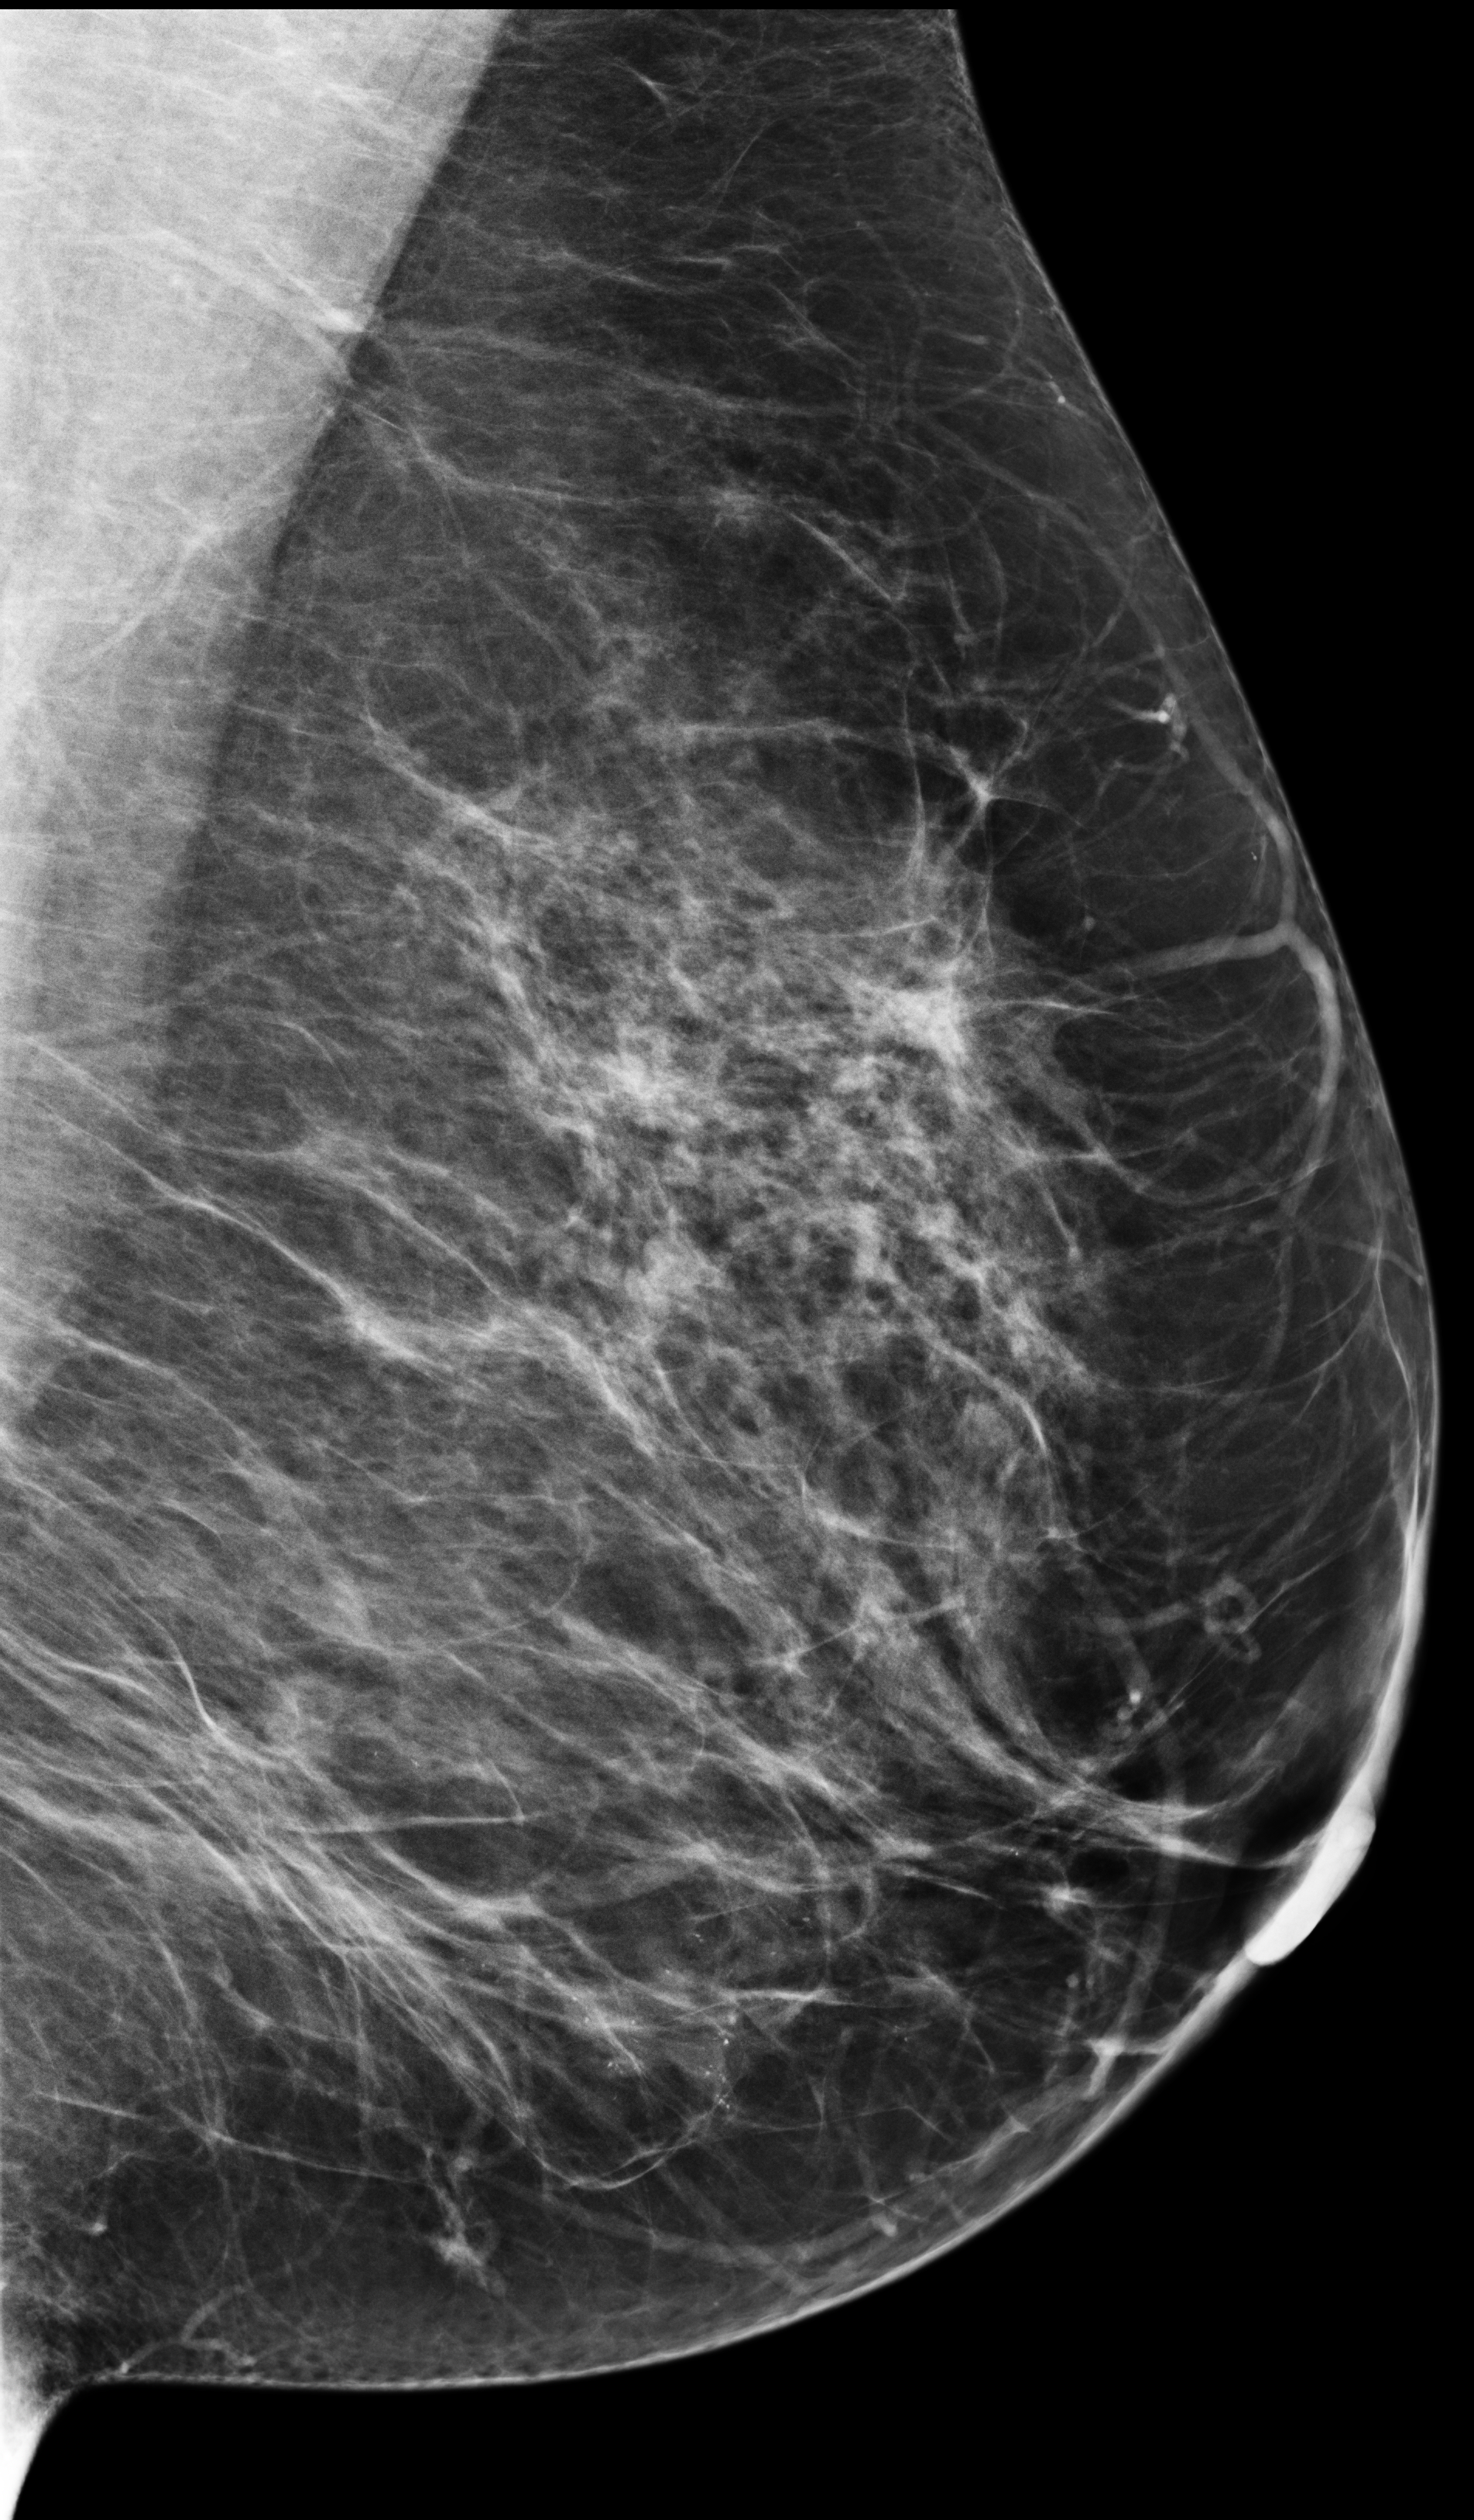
Digital mammography, left breast, mediolateral oblique (MLO) projection.
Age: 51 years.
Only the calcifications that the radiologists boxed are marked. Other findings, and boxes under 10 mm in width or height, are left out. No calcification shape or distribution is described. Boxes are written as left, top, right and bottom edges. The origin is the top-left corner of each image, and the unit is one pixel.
Marked in image 1: calcifications, at {"left": 446, "top": 1891, "right": 975, "bottom": 2144}.
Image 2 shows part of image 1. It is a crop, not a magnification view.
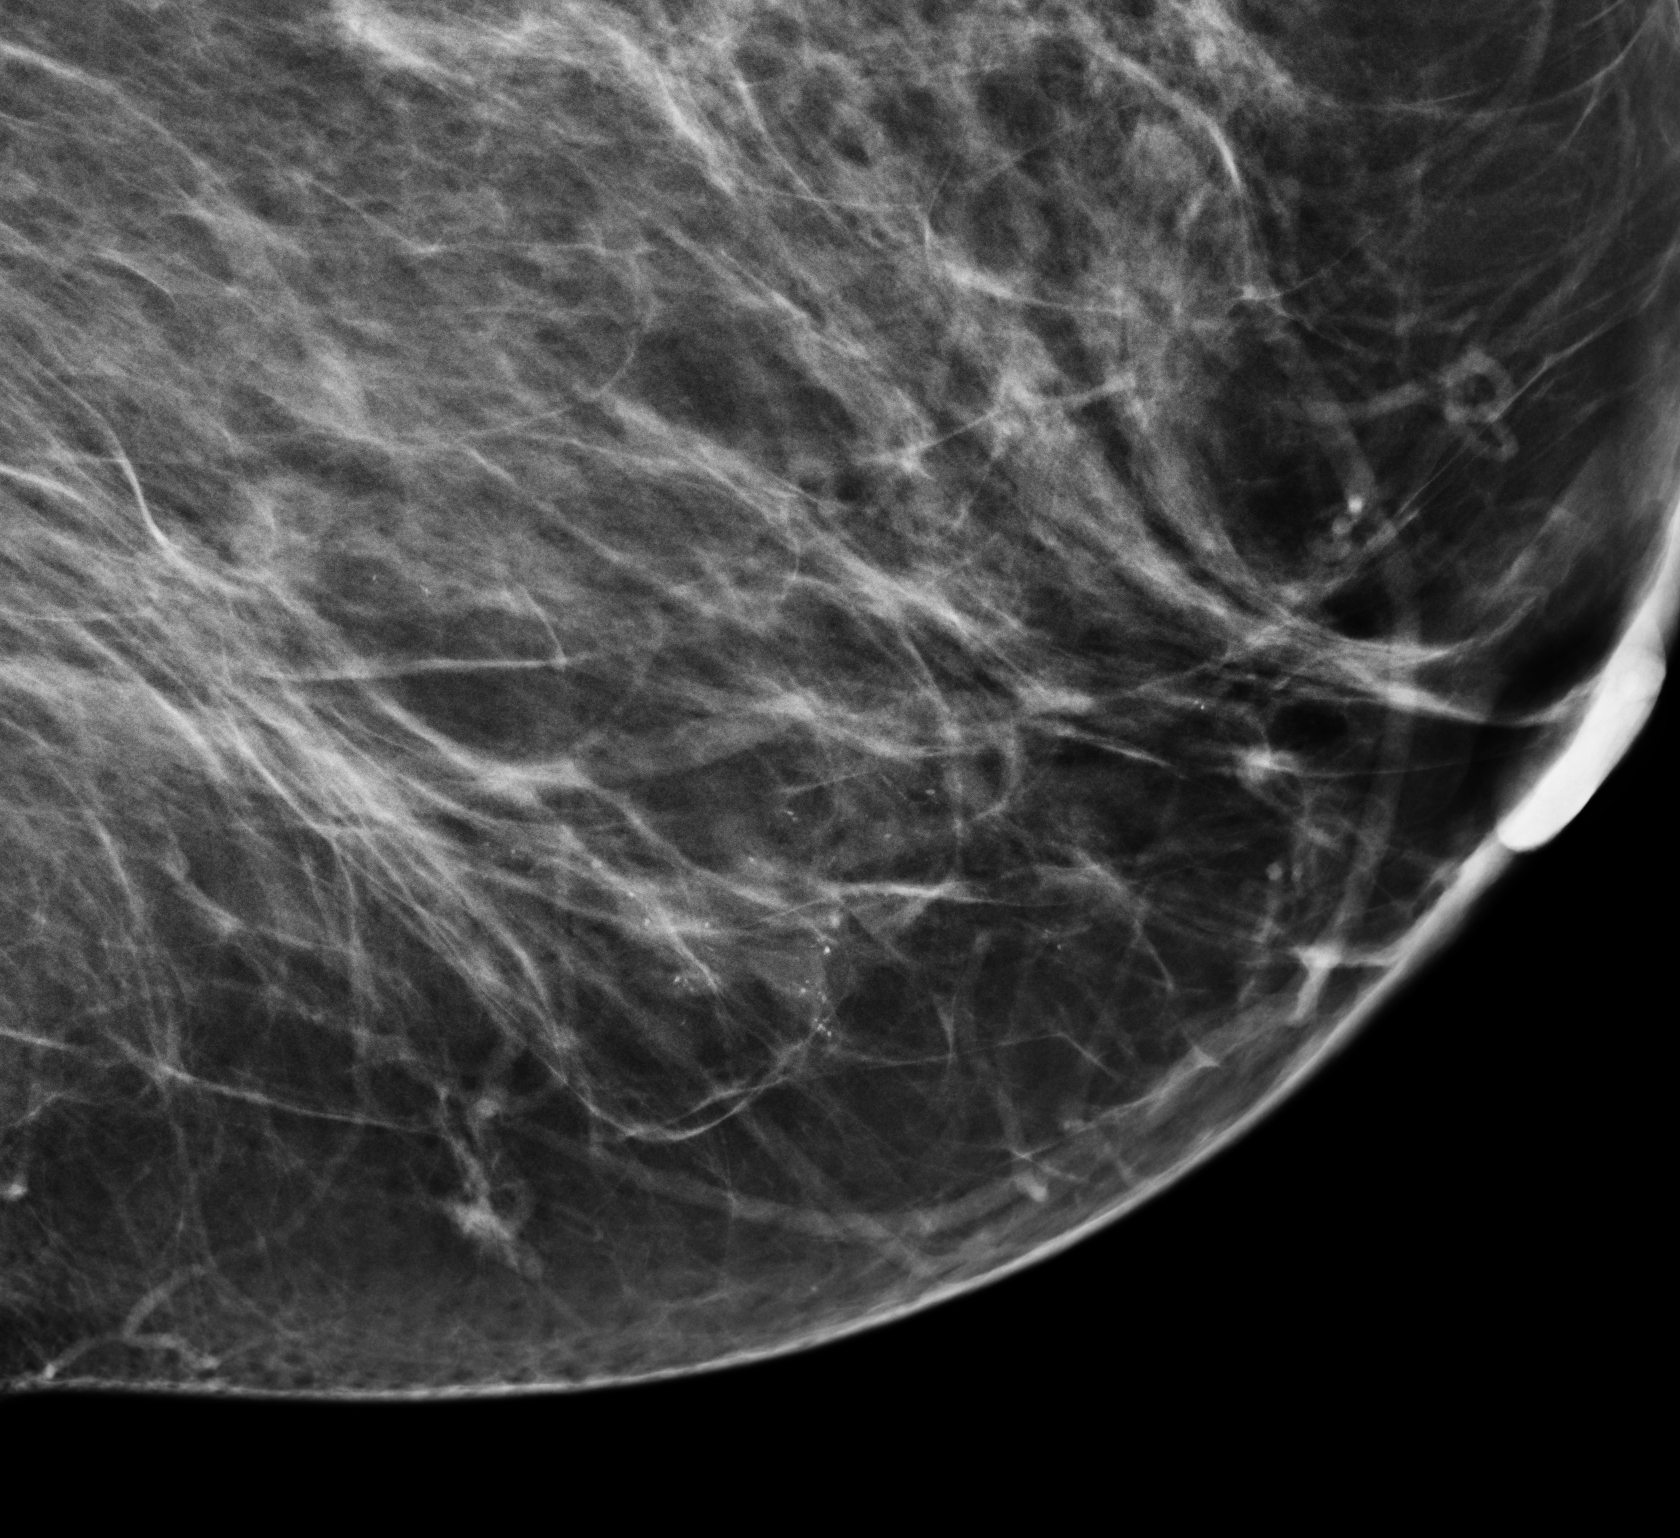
The marked calcifications lie within {"left": 465, "top": 755, "right": 1149, "bottom": 1082} in image 2.